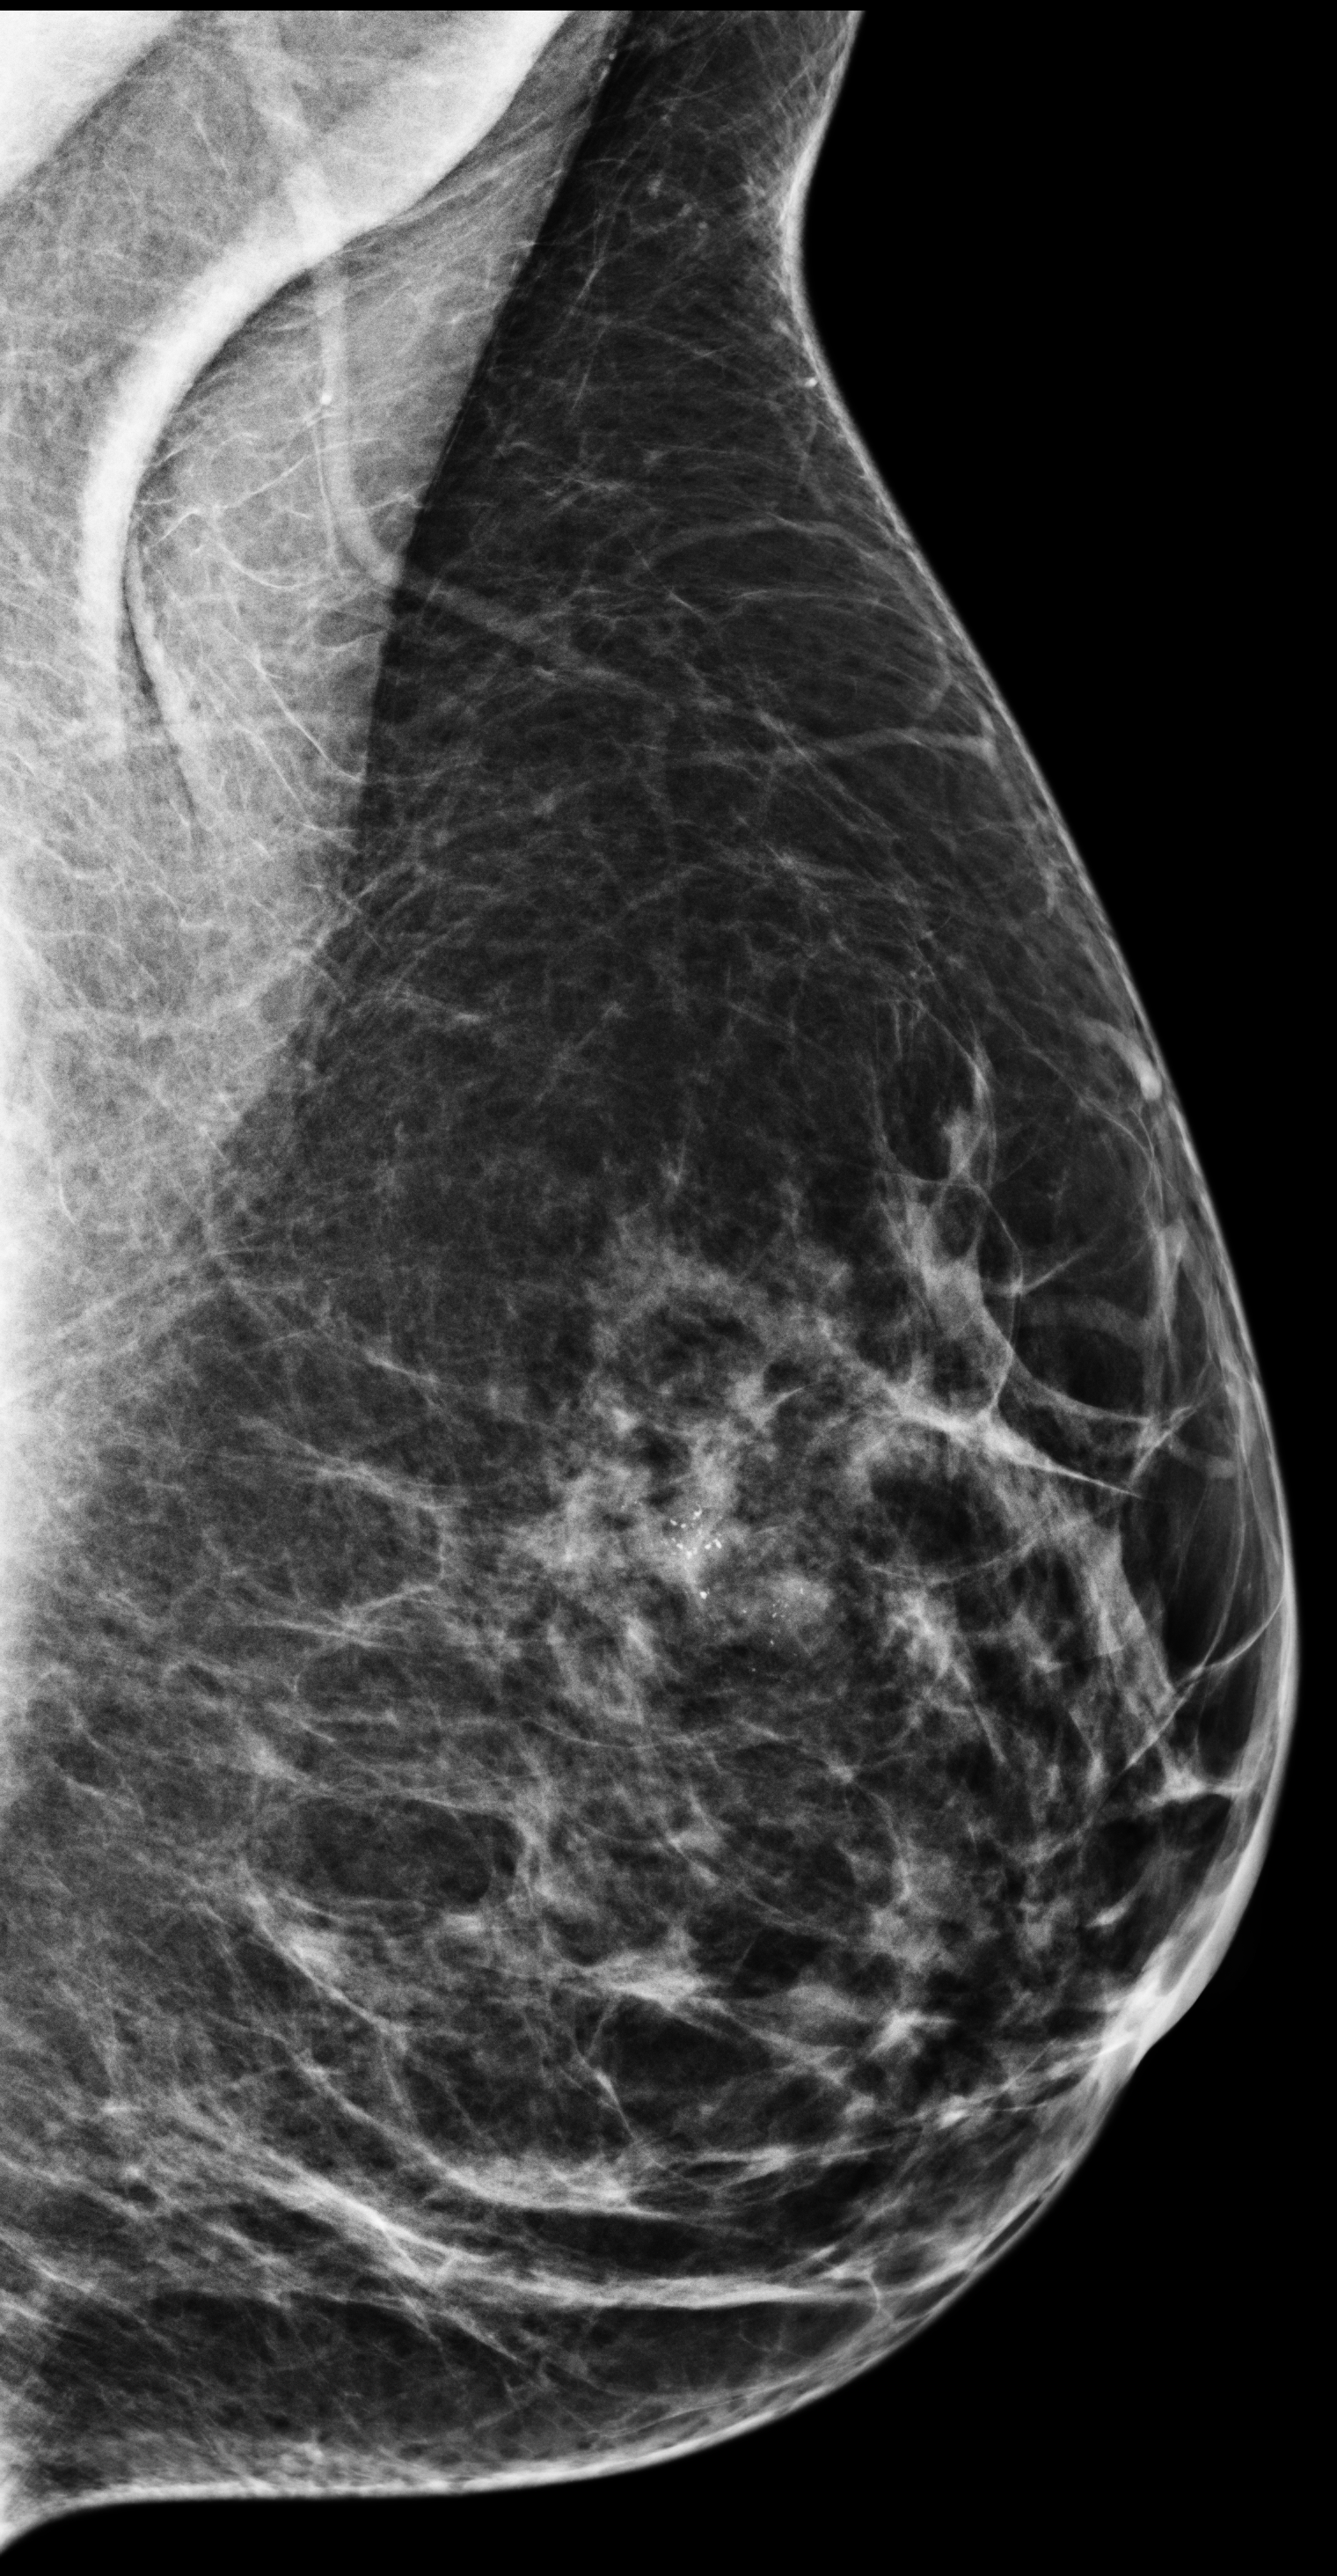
Mammogram of the left breast, mediolateral oblique (MLO) view.
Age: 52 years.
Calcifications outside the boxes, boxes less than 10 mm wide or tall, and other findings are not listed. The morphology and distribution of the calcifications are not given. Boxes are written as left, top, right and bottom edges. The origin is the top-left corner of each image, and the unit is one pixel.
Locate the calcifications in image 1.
Marked in image 1: microcalcifications, at {"left": 633, "top": 1457, "right": 856, "bottom": 1680}.
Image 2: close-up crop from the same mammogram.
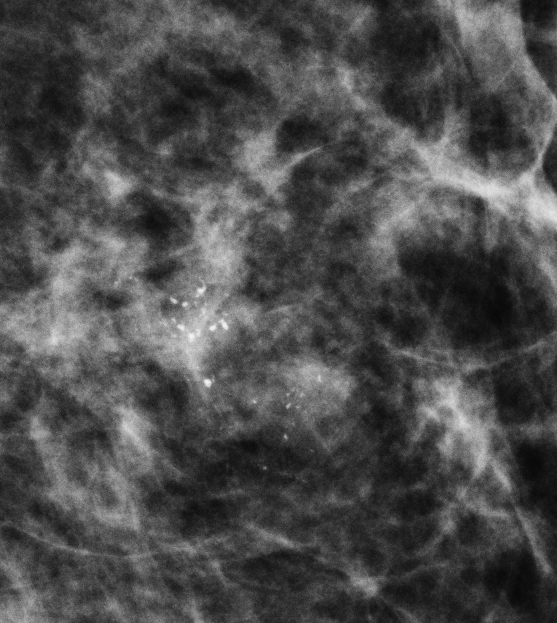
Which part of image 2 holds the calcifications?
In image 2, one box marks microcalcifications, at {"left": 128, "top": 226, "right": 381, "bottom": 479}.